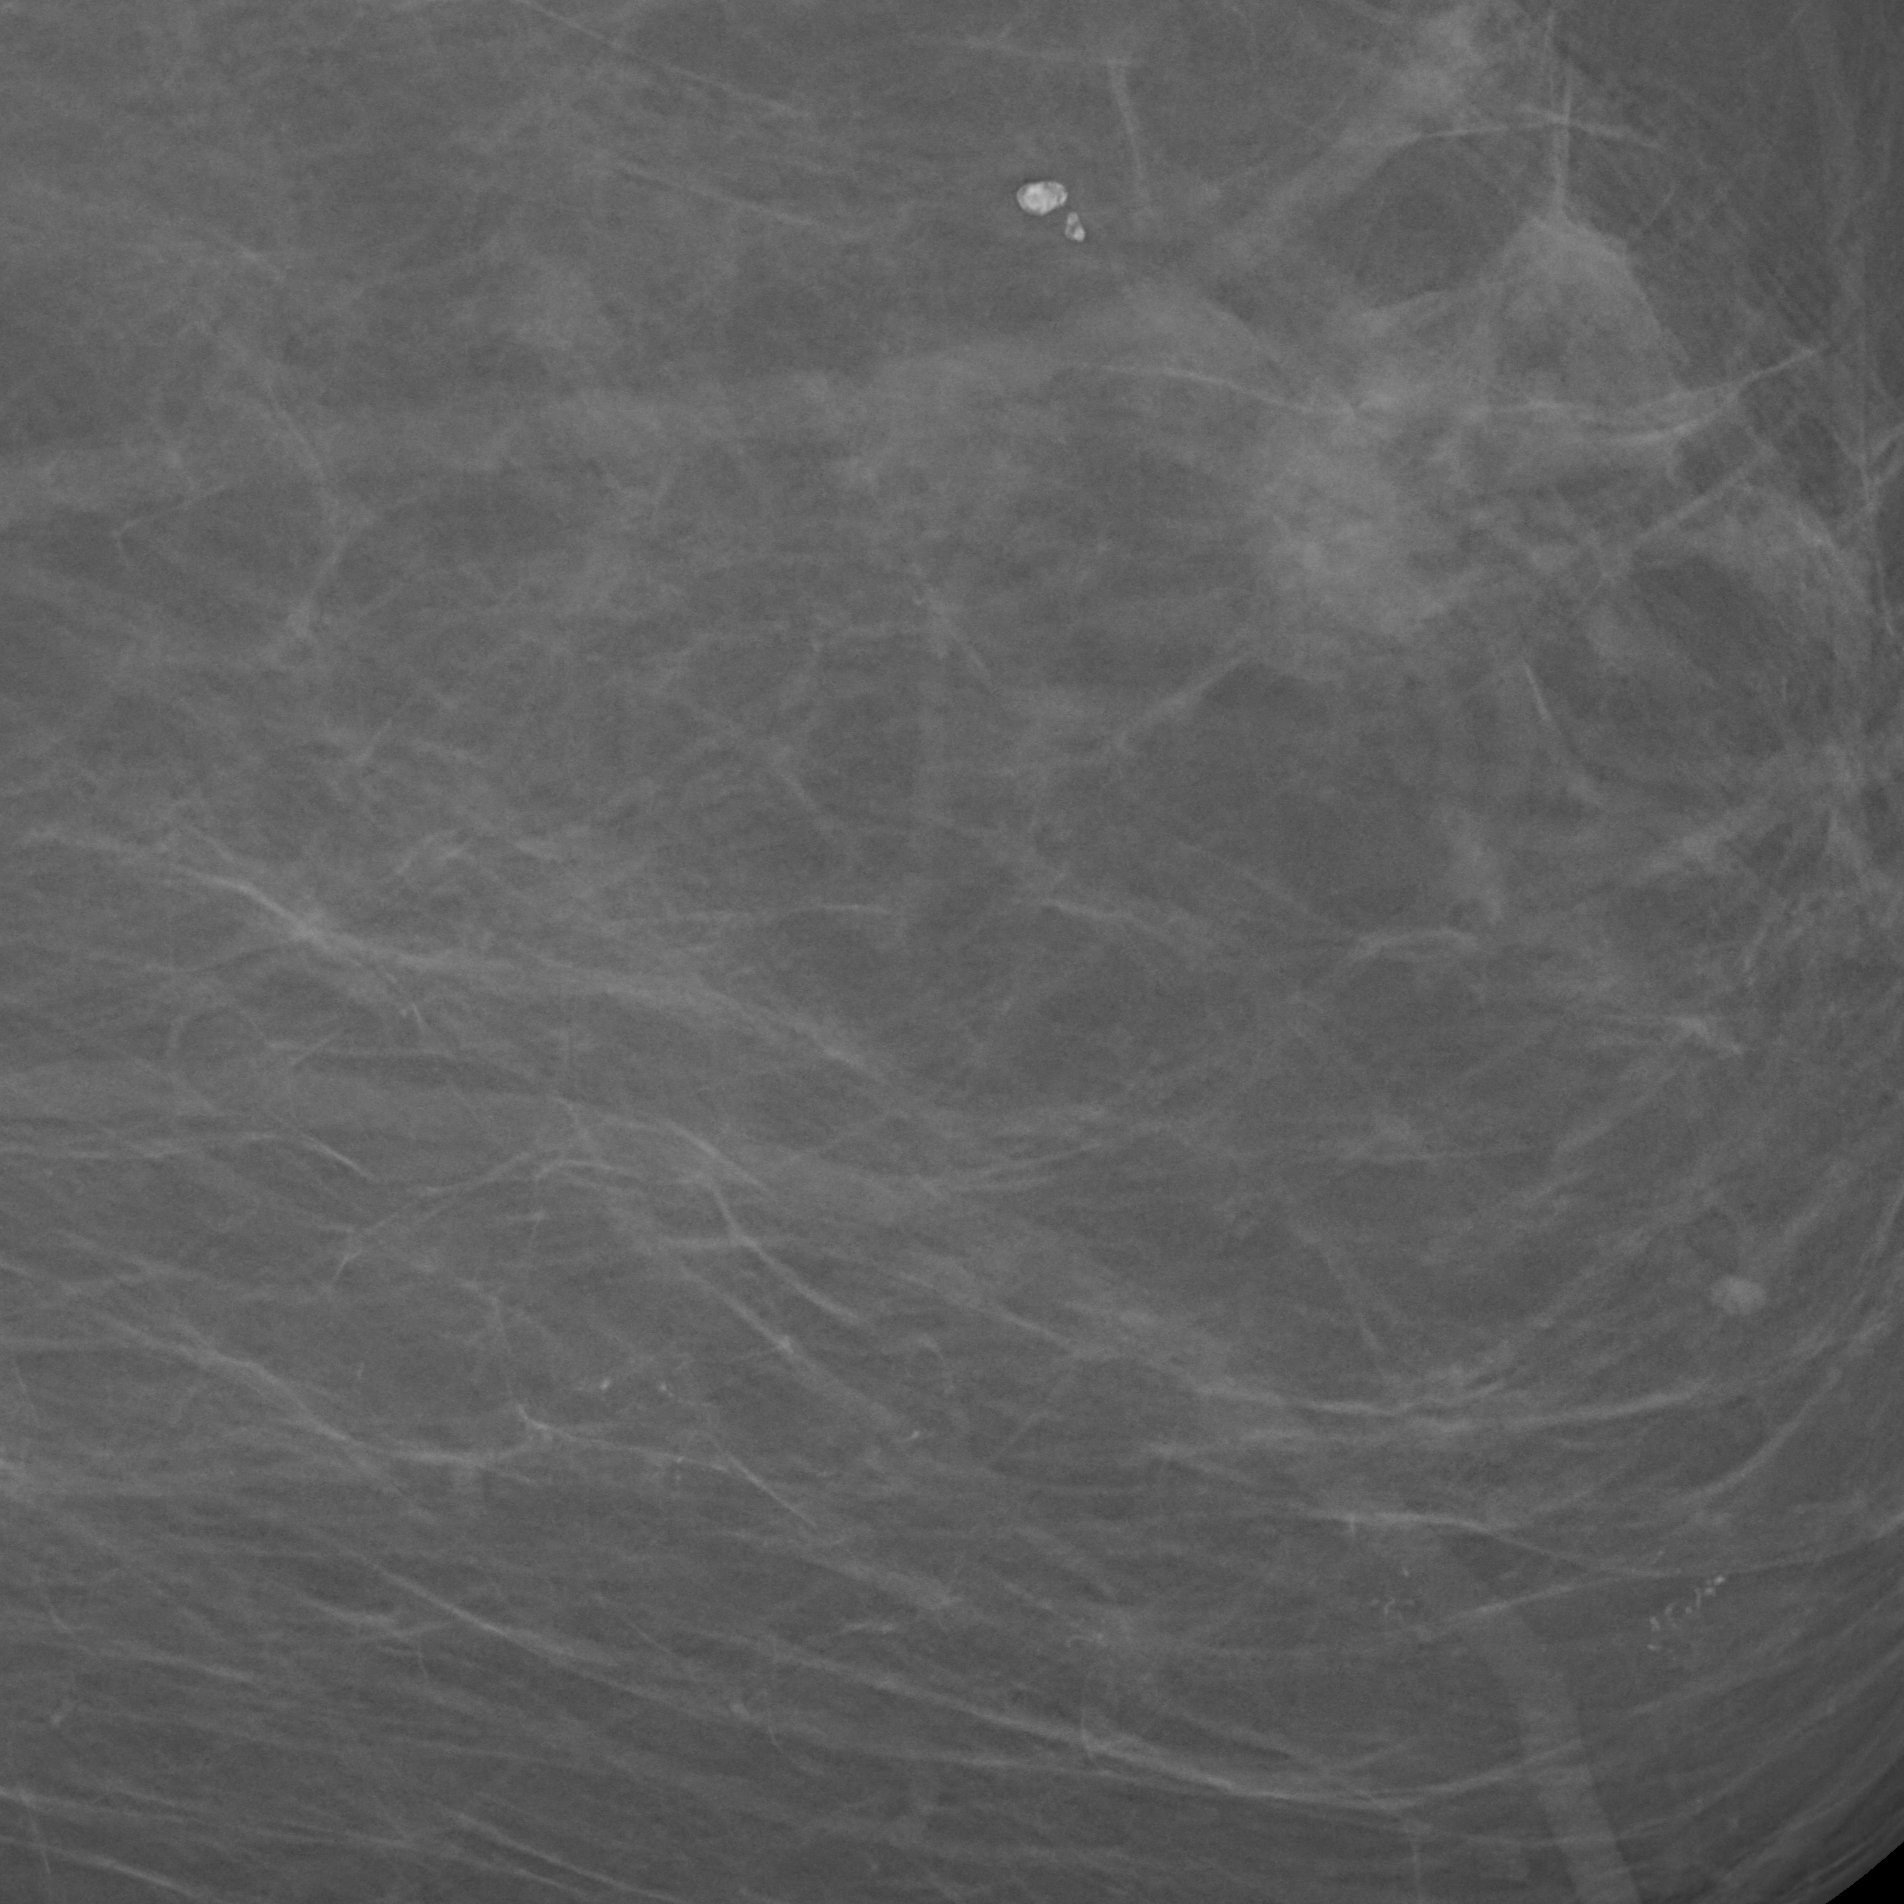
Close-up crop from a mammogram.
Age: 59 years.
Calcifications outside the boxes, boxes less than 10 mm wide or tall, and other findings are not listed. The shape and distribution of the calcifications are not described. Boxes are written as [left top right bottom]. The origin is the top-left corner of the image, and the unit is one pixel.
The radiologists marked calcifications: [40 1343 1816 1835].